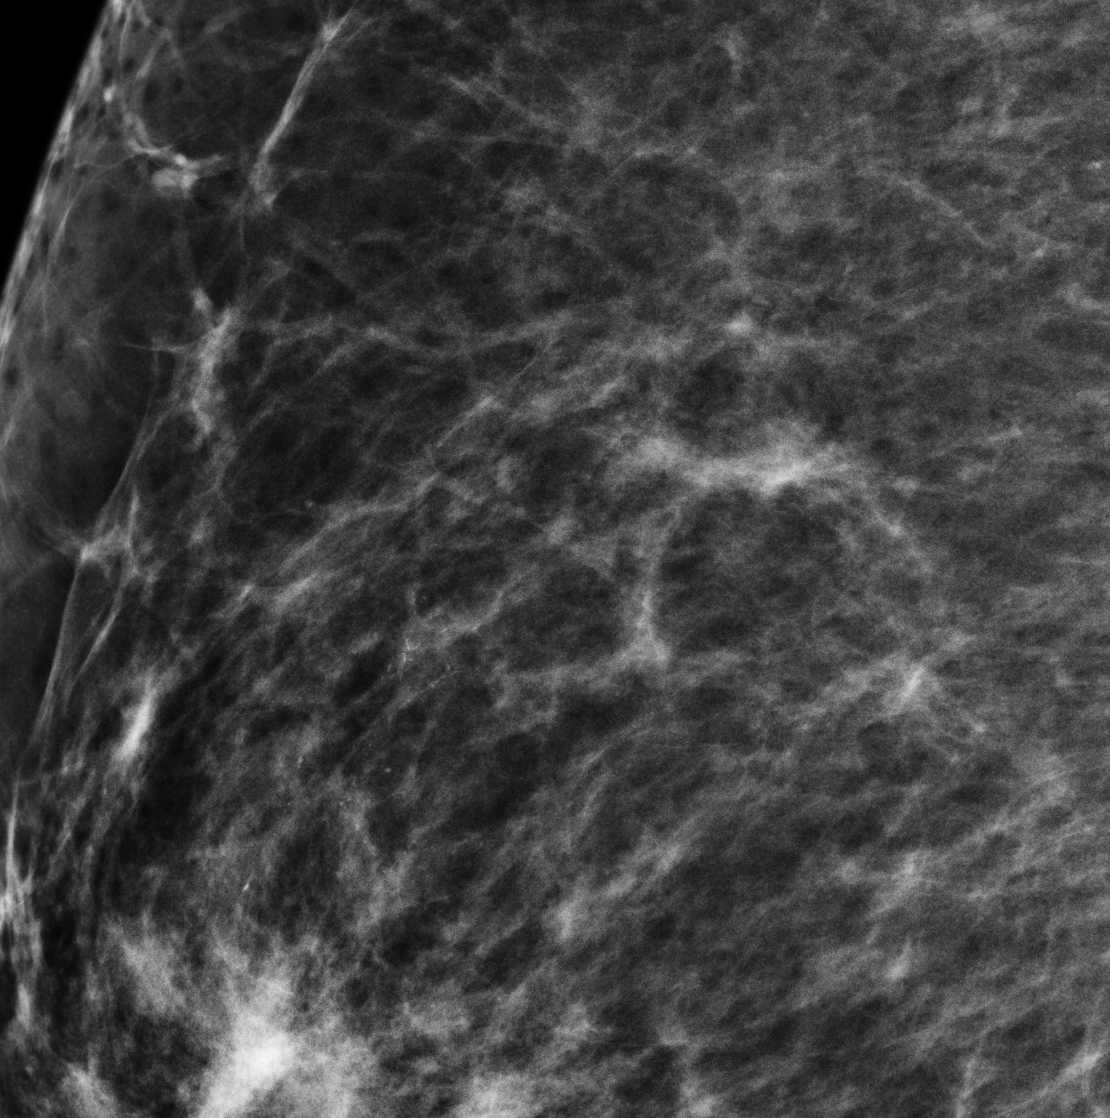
Close-up crop from a mammogram.
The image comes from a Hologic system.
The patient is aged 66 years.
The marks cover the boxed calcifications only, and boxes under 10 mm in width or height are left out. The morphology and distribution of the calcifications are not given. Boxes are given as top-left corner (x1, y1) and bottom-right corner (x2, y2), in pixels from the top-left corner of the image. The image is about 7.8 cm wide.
Marked calcifications: (x1=229, y1=598, x2=482, y2=947)
Box size (width x height): about 18 x 24 mm